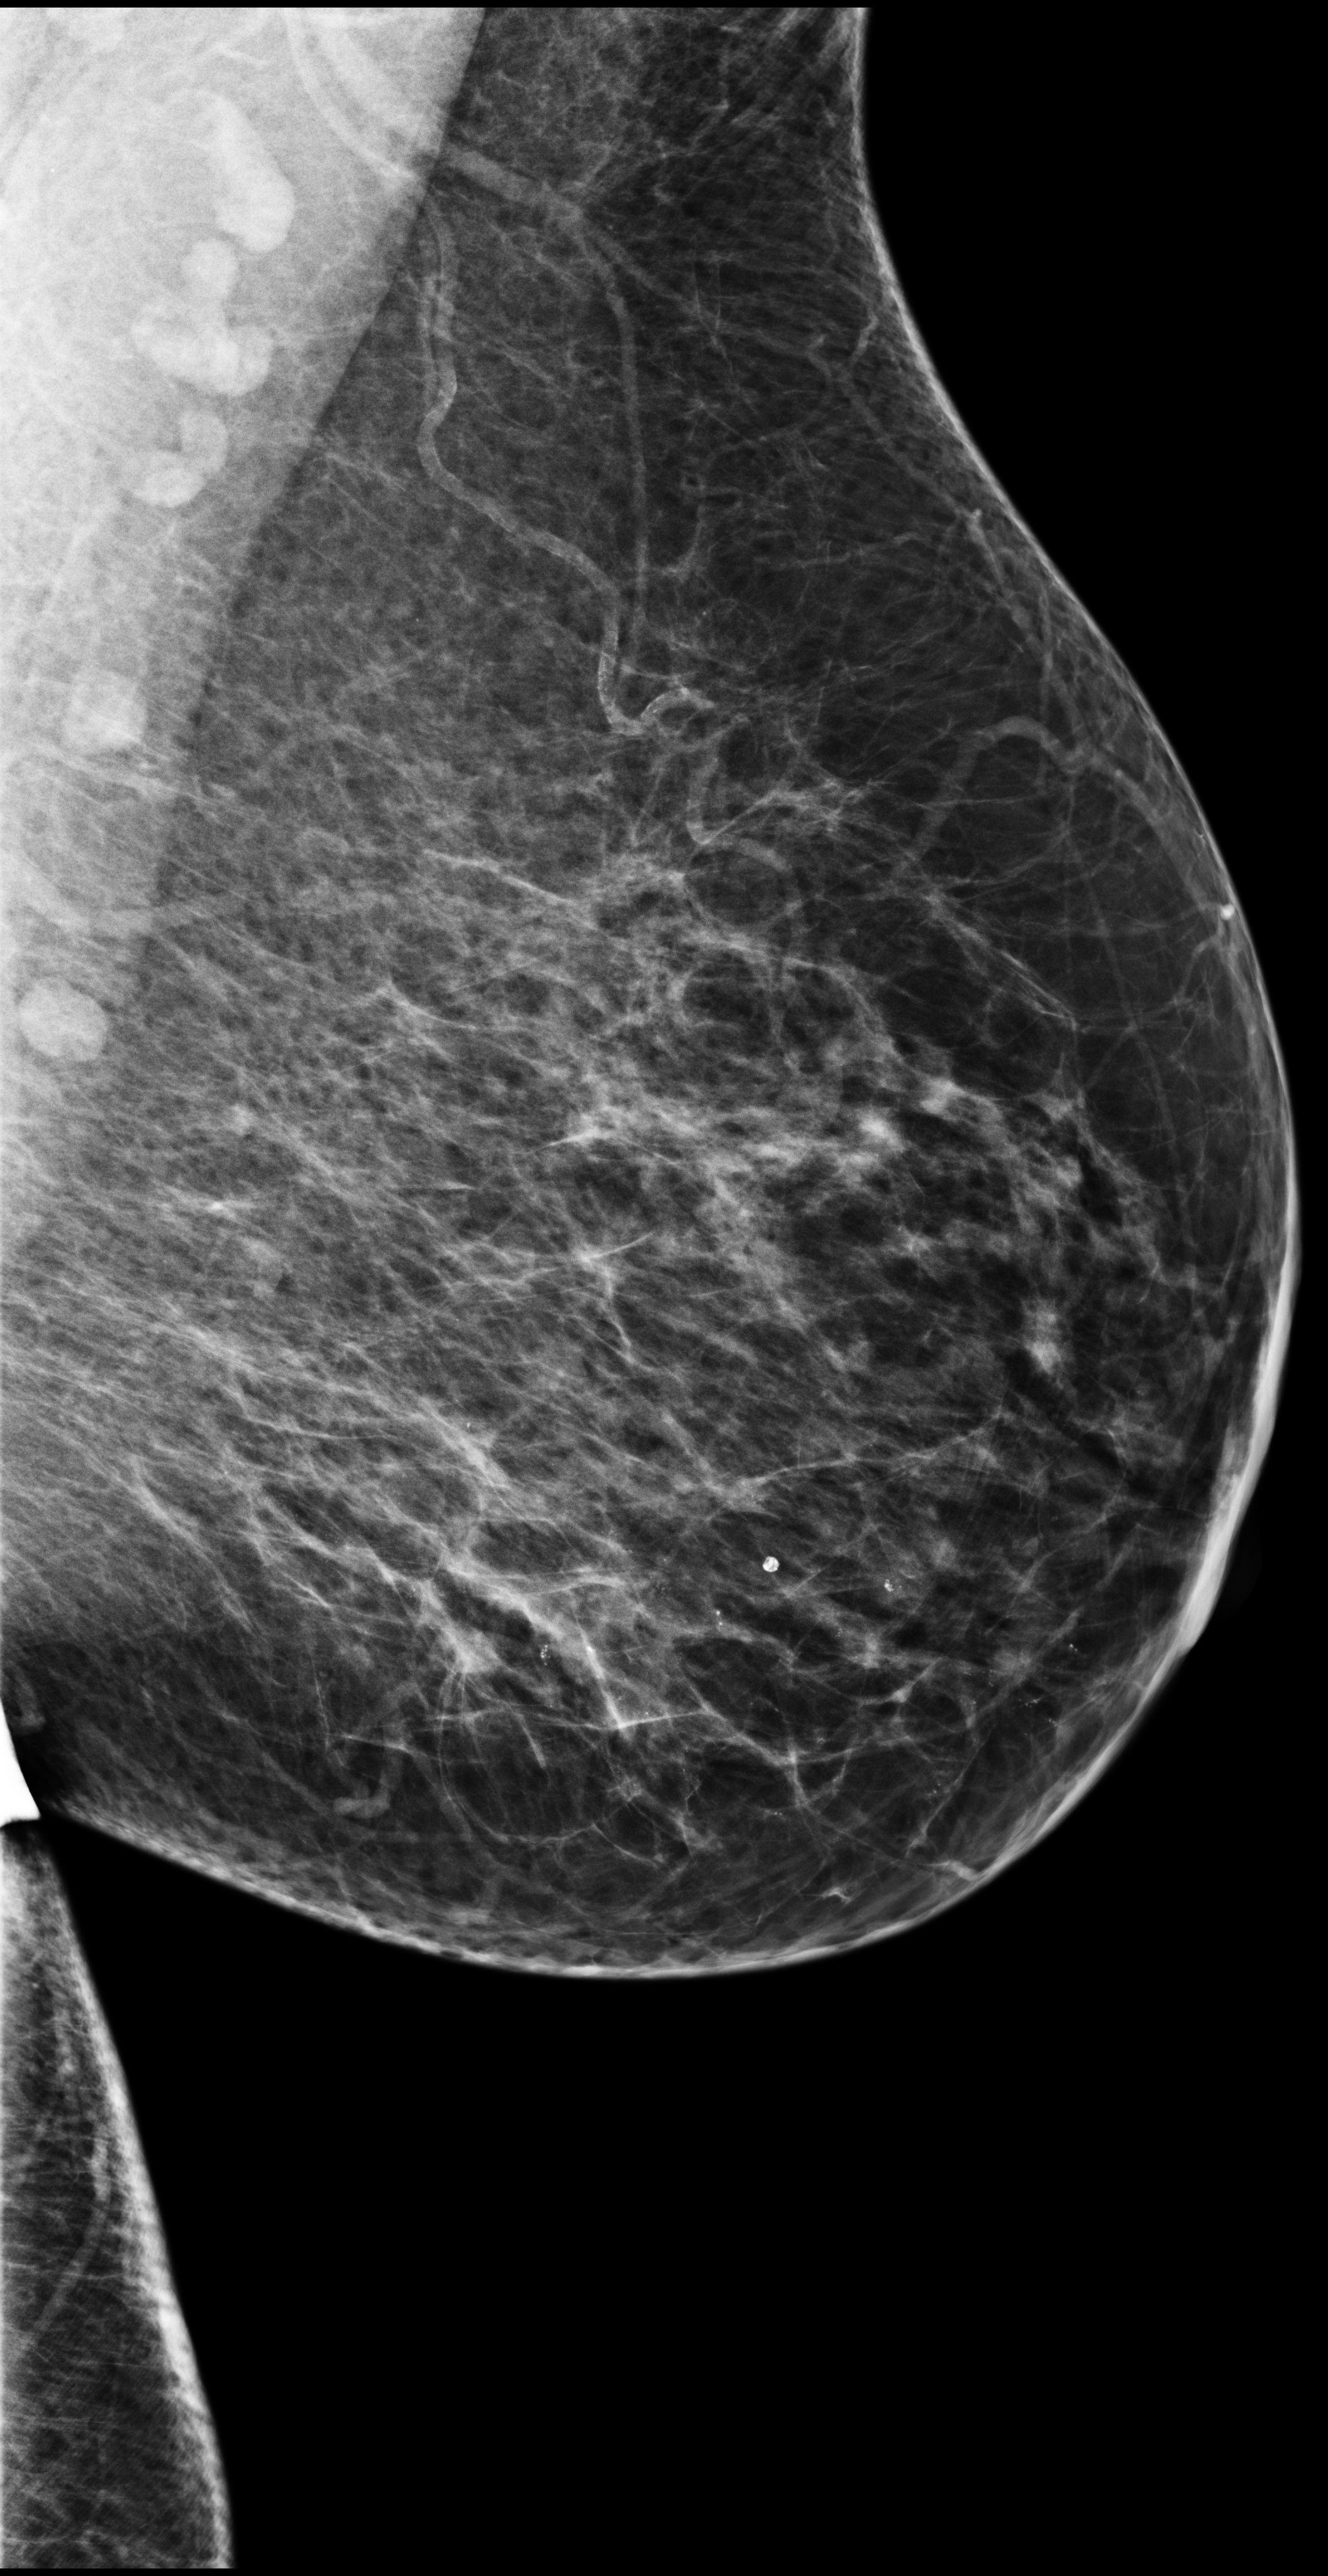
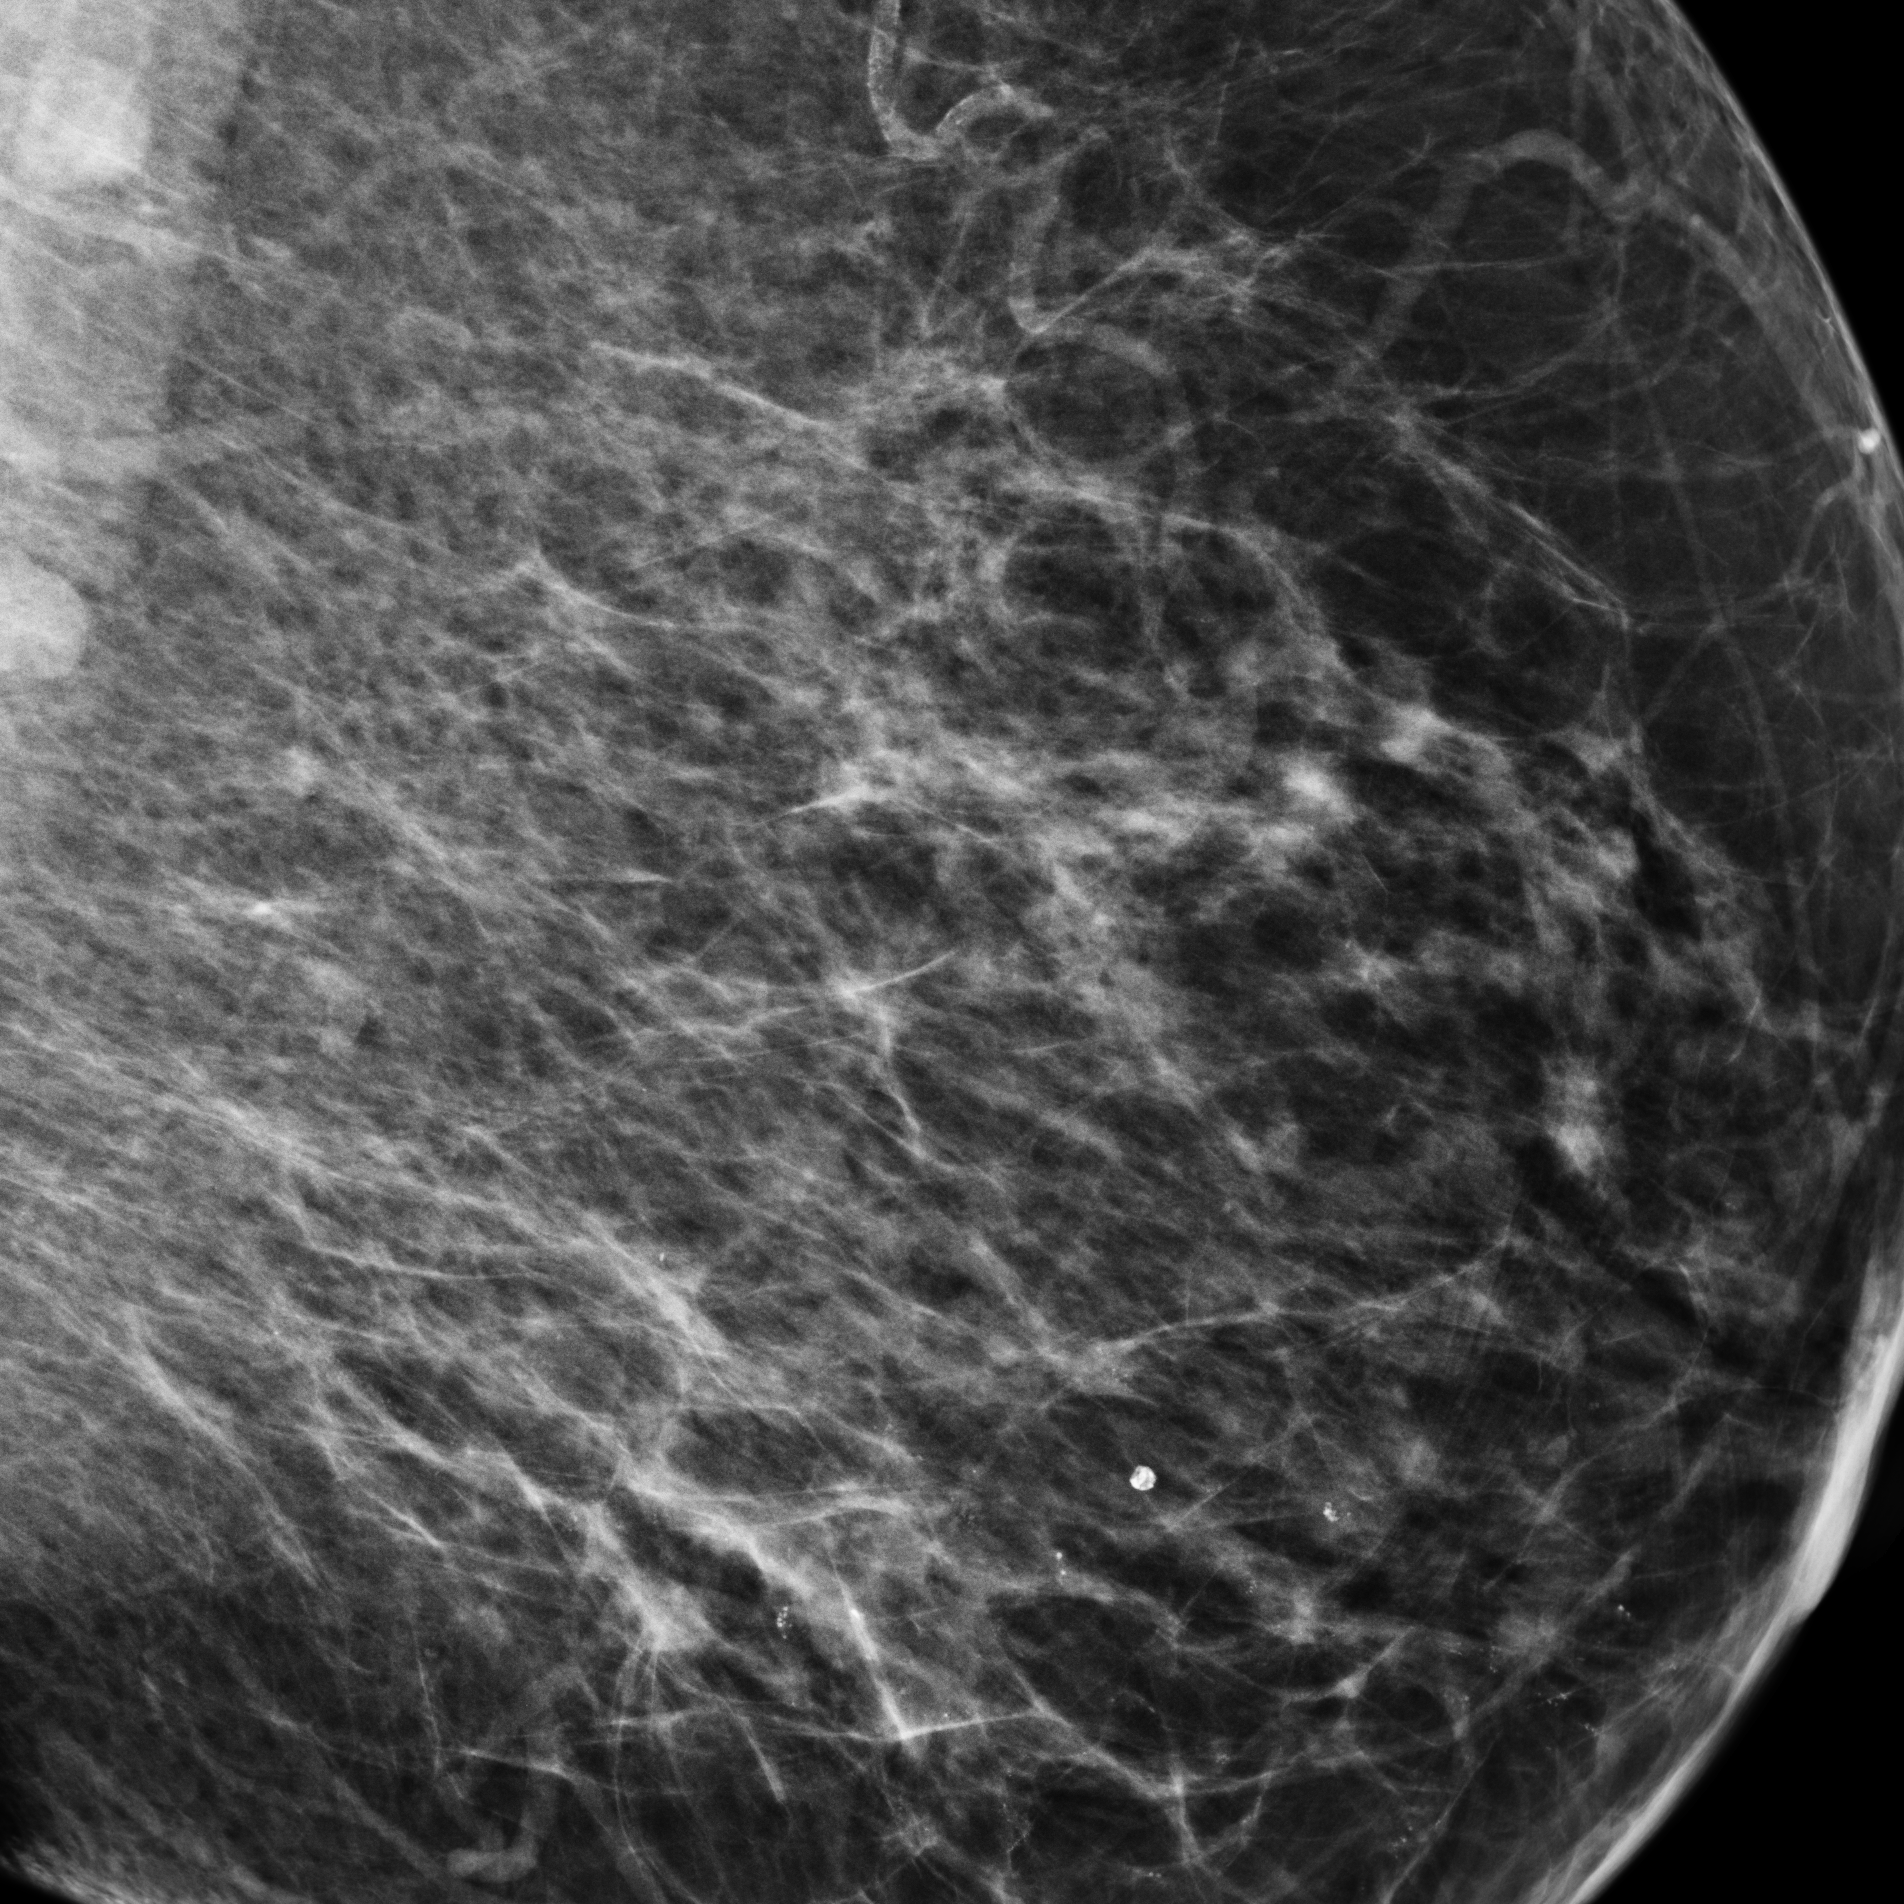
Left MLO mammogram.
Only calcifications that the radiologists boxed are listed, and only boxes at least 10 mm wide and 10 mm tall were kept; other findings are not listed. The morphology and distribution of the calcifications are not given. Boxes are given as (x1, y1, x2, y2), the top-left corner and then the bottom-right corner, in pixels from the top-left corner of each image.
In image 1, one box marks calcifications, at (367, 1480, 1198, 1807).
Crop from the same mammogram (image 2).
In image 2, the box around the marked calcifications lies at (500, 1345, 1822, 1865).